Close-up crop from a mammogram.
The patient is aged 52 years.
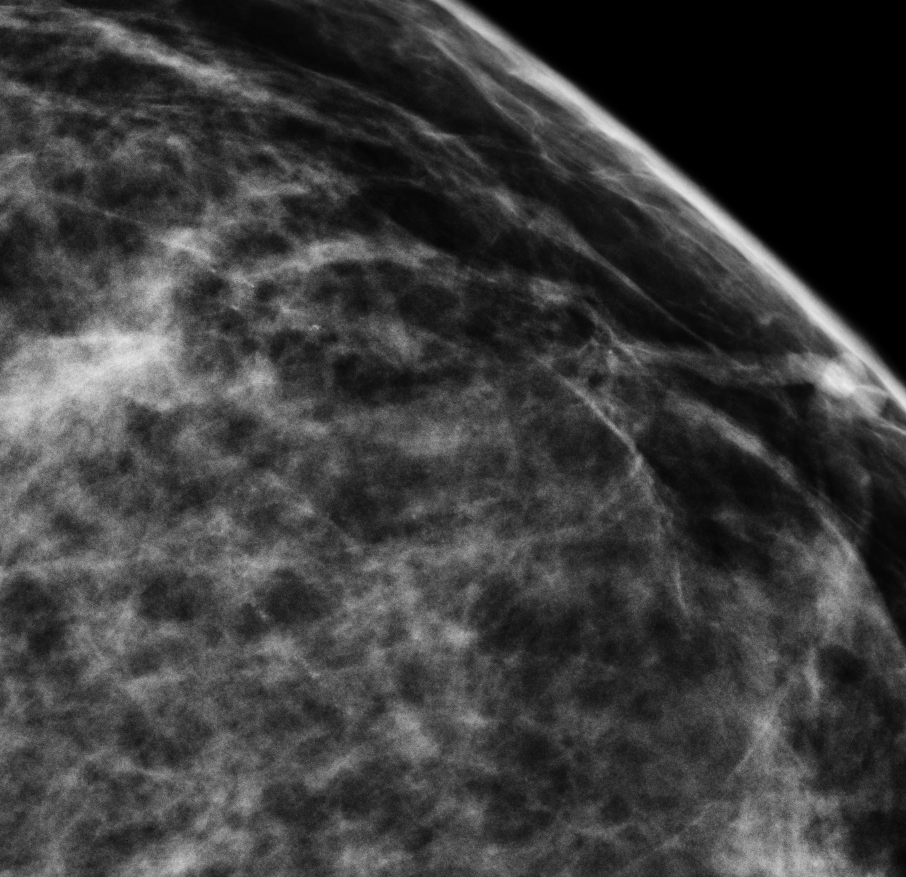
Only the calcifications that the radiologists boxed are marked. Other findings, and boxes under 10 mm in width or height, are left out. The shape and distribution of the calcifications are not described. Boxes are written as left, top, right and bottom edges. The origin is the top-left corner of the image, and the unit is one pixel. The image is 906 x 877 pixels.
Marked: microcalcifications, at (left=121, top=184, right=438, bottom=473).